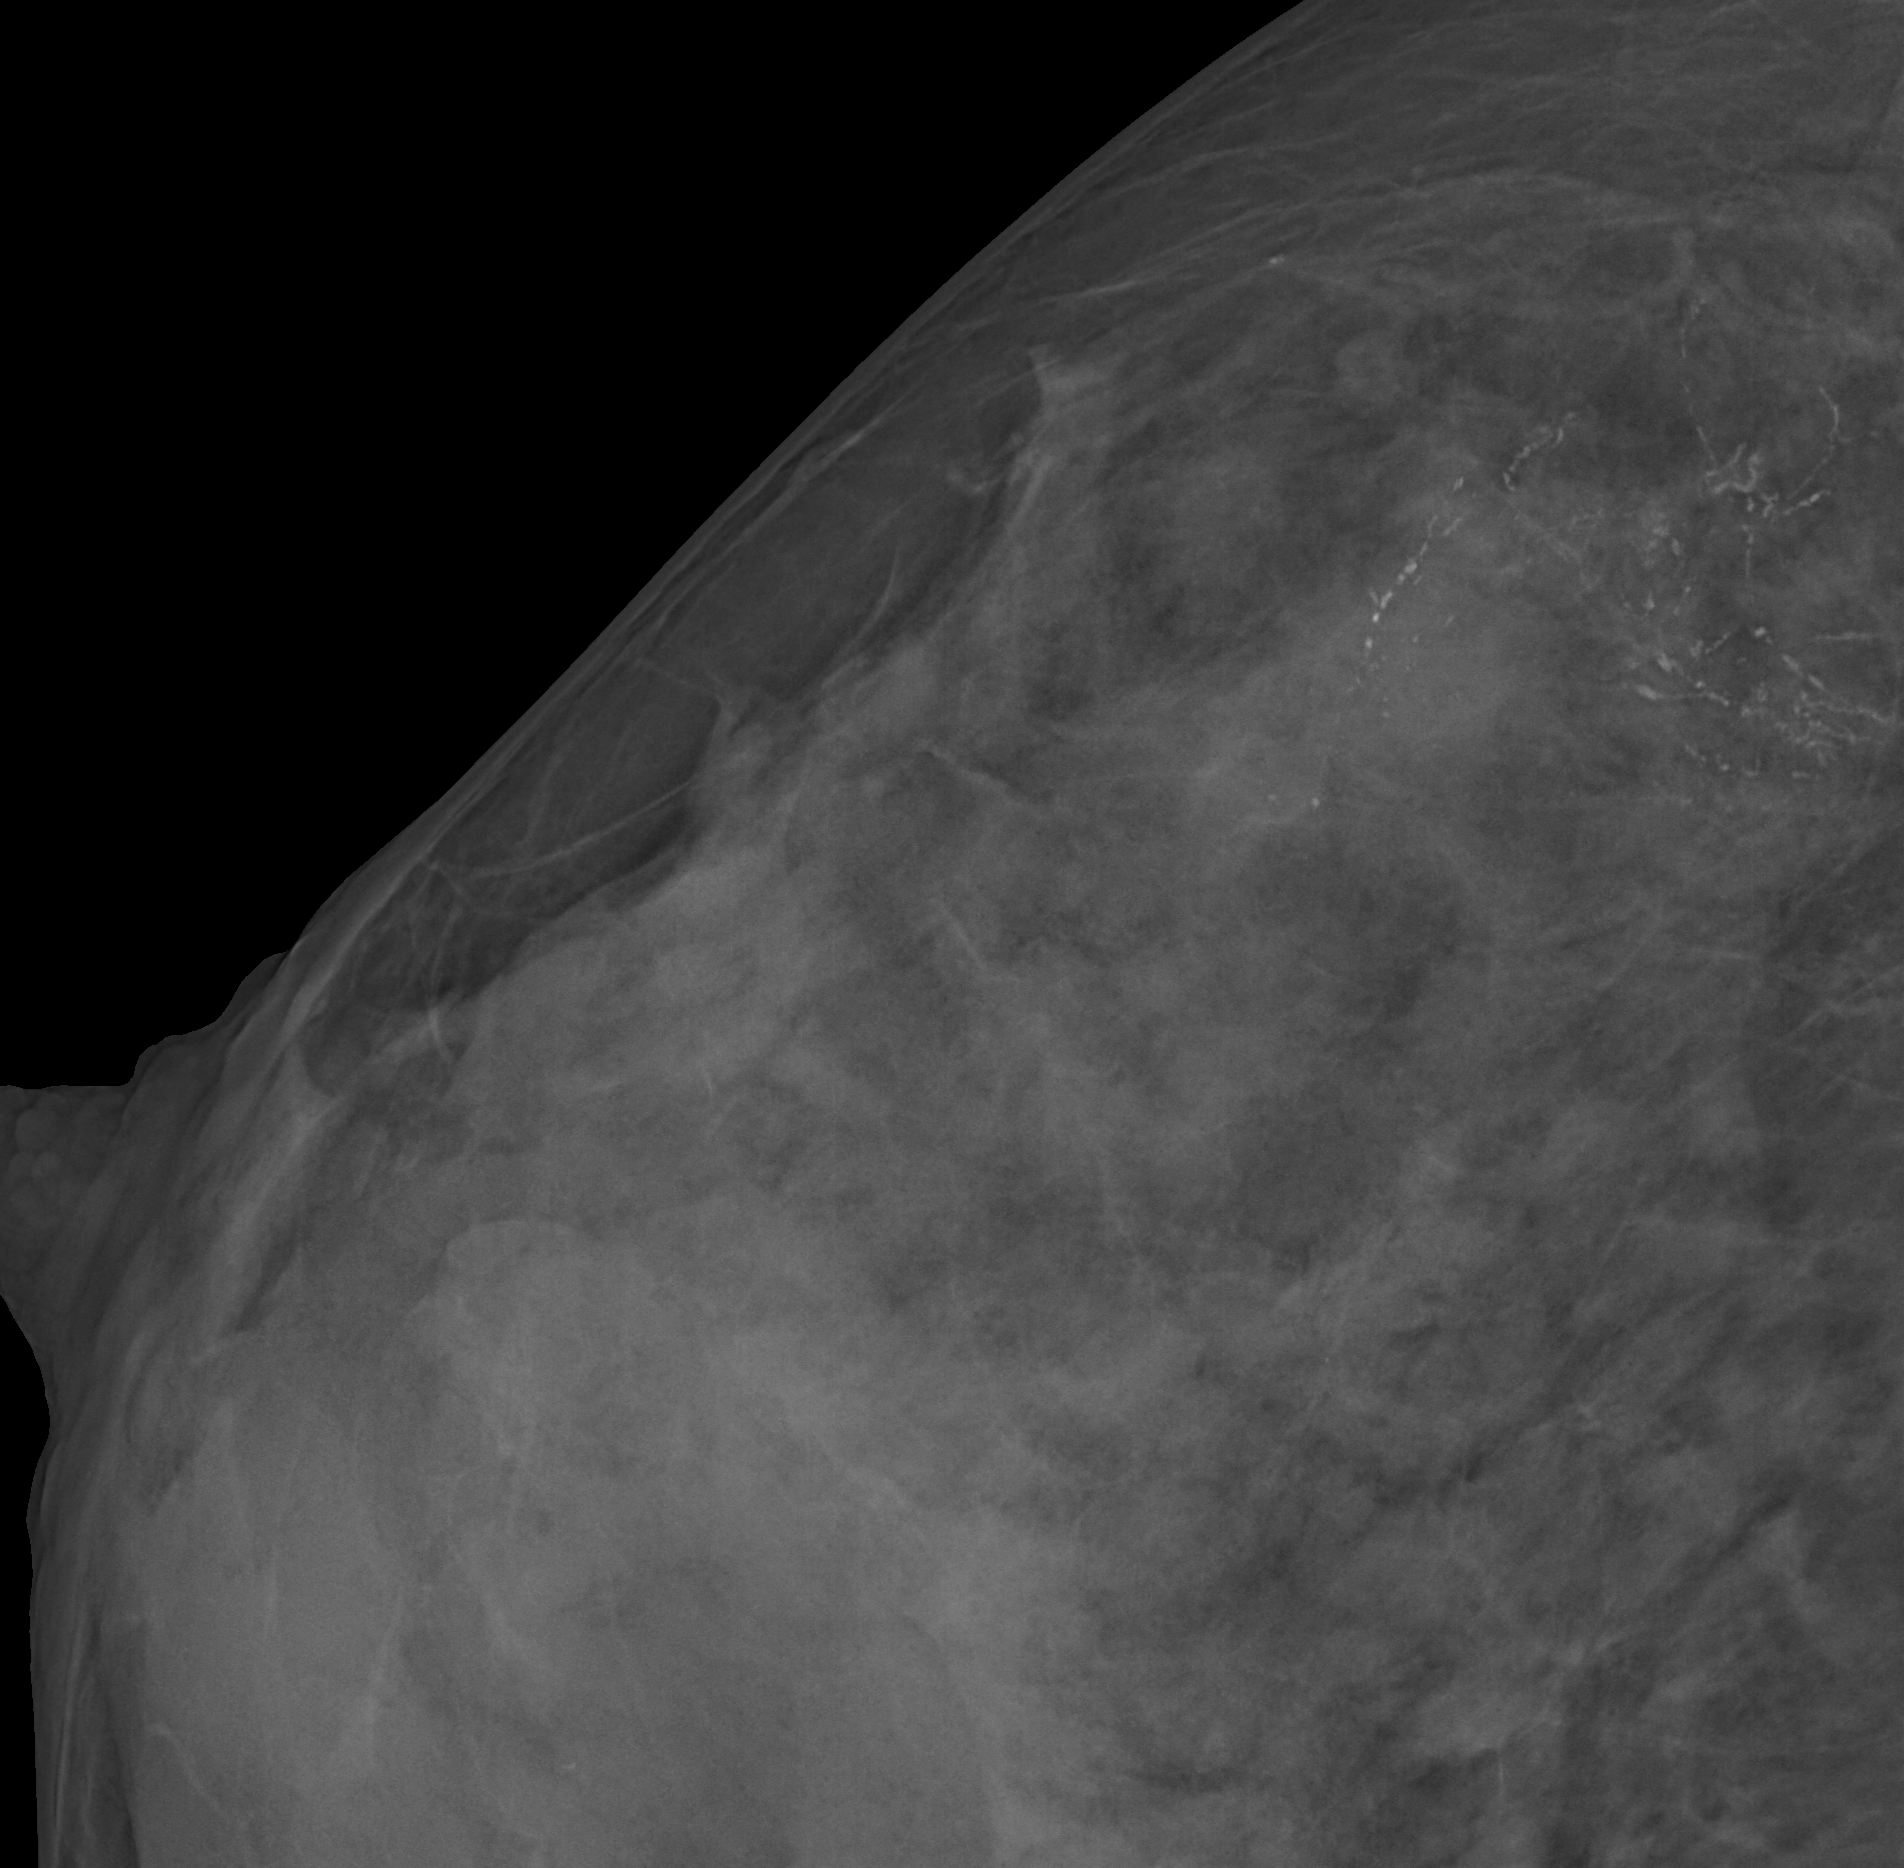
Cropped detail of a digital mammogram.
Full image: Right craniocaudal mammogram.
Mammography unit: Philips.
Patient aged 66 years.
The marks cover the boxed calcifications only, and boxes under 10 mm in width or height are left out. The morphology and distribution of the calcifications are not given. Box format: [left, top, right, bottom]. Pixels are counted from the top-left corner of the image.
Marked: microcalcifications, at [1282, 334, 1813, 848] and [1568, 276, 1904, 800].